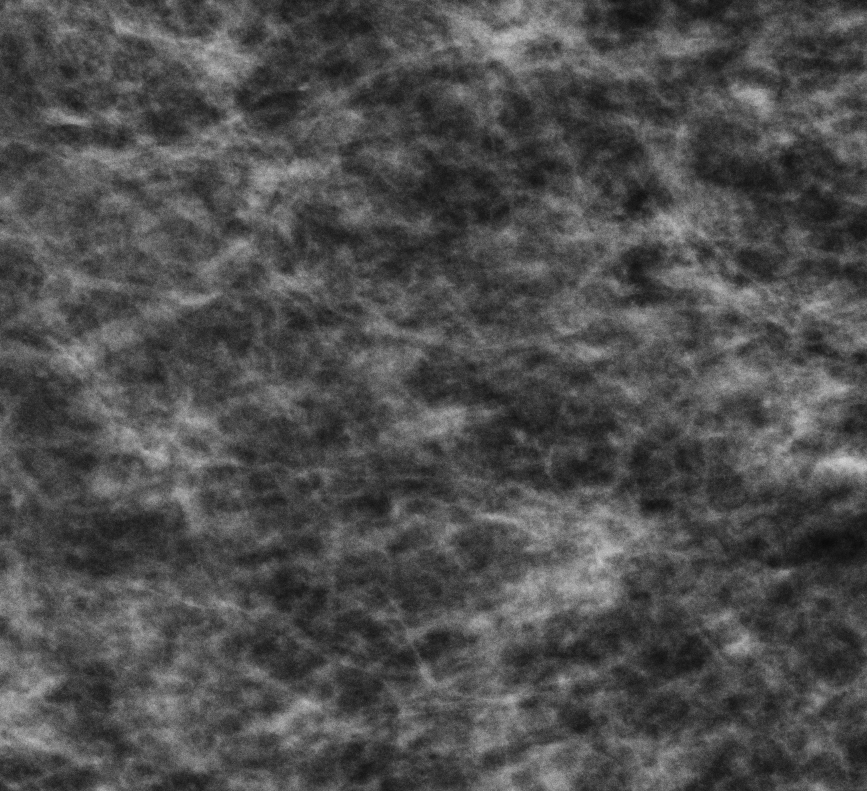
Close-up crop from a mammogram.
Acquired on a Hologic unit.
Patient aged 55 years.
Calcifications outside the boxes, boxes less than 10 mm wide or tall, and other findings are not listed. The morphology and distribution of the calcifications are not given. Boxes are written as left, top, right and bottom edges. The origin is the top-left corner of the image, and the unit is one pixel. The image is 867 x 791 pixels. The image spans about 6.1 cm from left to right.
Marked: microcalcifications, at {"left": 64, "top": 359, "right": 293, "bottom": 543}.
The box measures about 16 x 13 mm (width x height).